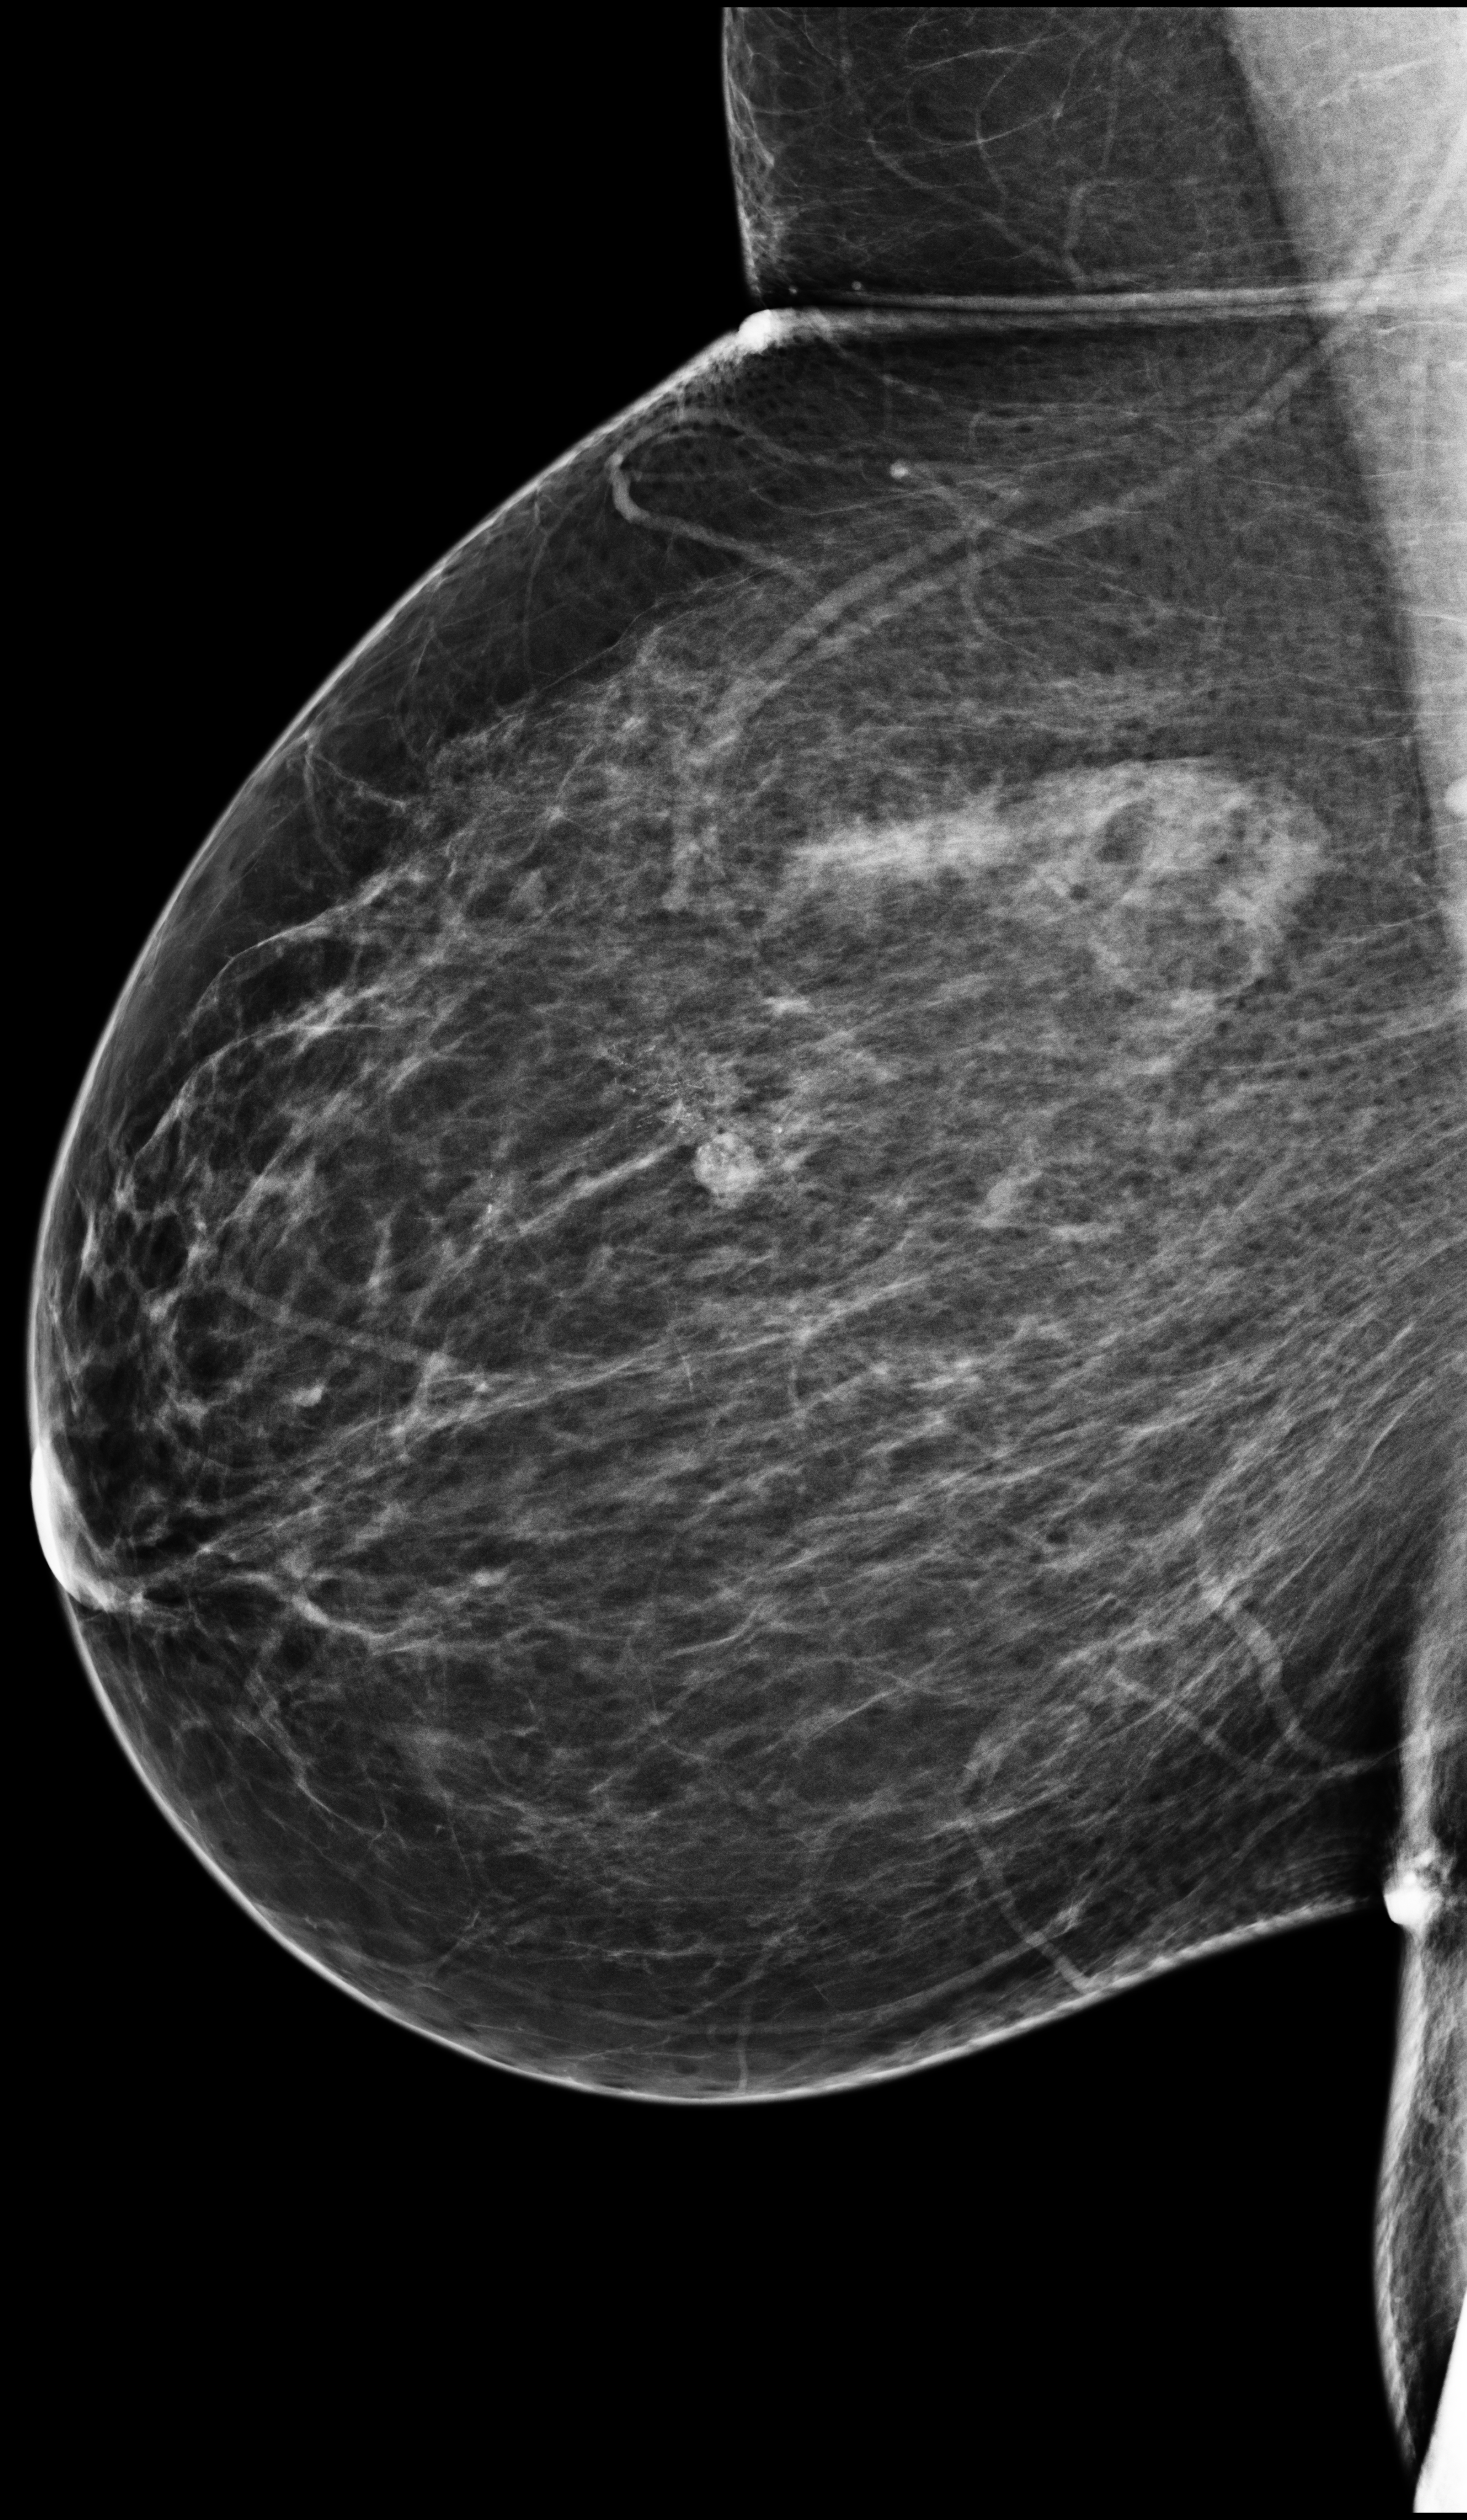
Examination: mammography. Right breast, mediolateral oblique view.
Acquired on a Hologic unit.
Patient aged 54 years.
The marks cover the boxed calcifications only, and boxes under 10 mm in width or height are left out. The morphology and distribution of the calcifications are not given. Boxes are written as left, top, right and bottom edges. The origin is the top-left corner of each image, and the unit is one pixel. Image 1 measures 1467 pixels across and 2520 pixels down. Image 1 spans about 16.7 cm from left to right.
Marked in image 1: microcalcifications, at {"left": 430, "top": 1165, "right": 536, "bottom": 1278} and {"left": 561, "top": 1047, "right": 756, "bottom": 1185}.
The boxes measure about 12 x 13 mm and 22 x 16 mm (width x height).
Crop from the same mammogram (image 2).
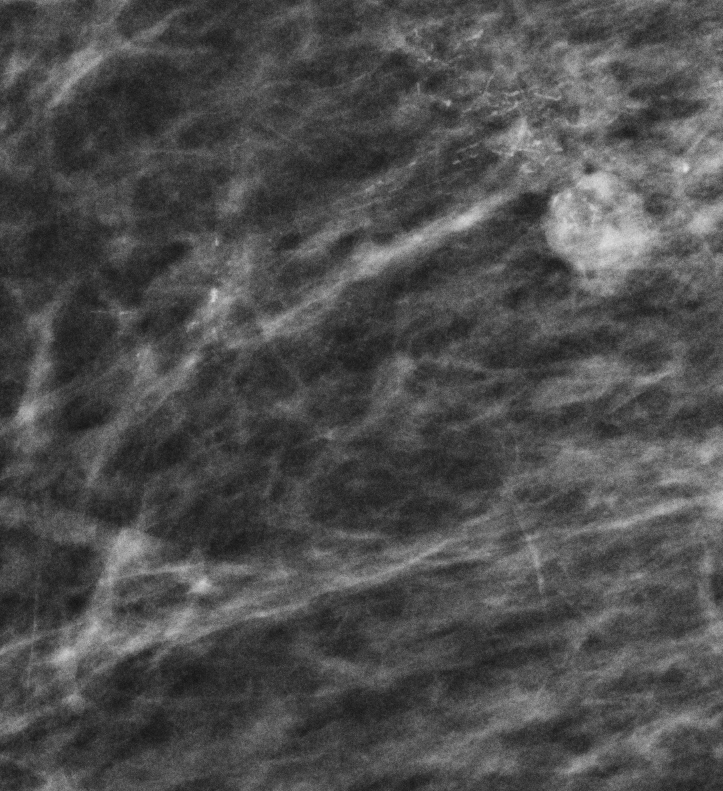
Within this crop (image 2) the boxes around the marked calcifications lie at {"left": 116, "top": 225, "right": 289, "bottom": 409} and {"left": 330, "top": 32, "right": 646, "bottom": 257}.